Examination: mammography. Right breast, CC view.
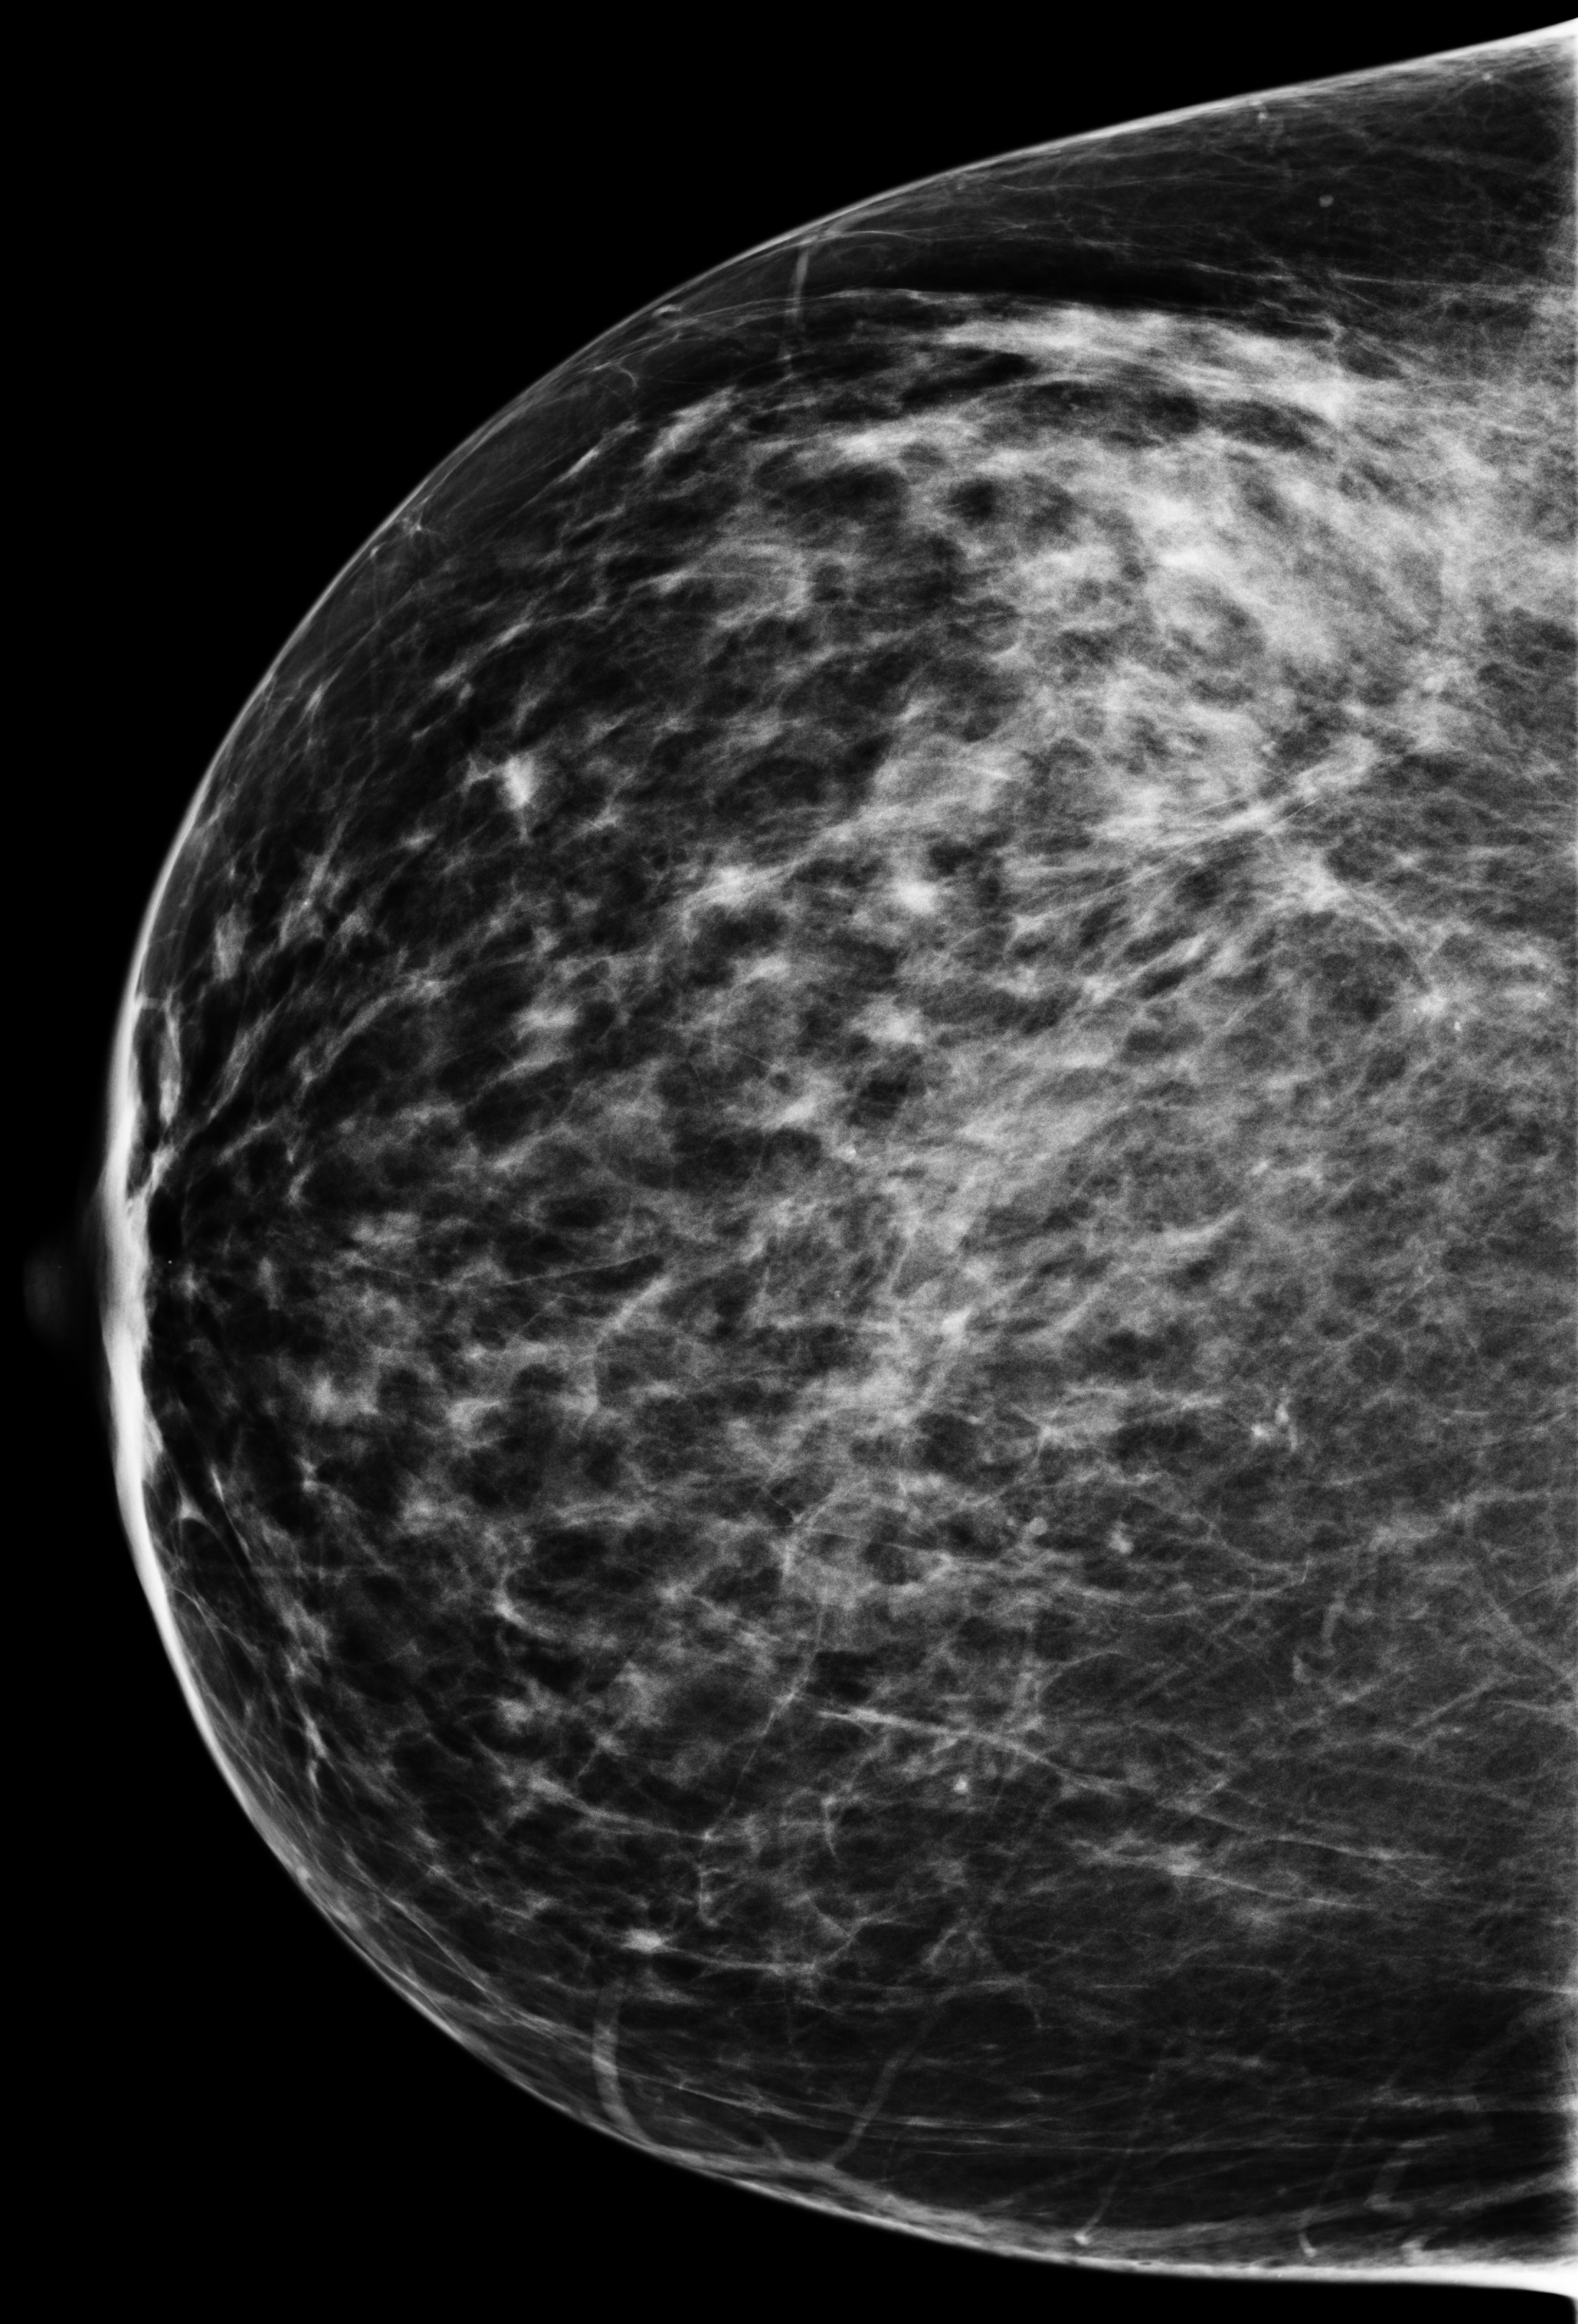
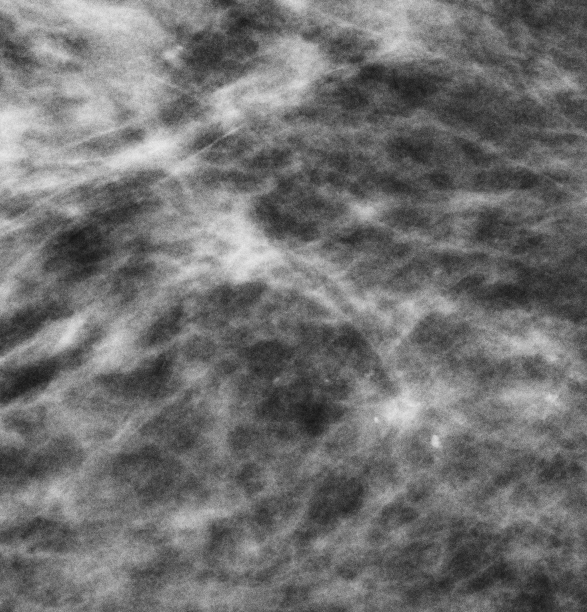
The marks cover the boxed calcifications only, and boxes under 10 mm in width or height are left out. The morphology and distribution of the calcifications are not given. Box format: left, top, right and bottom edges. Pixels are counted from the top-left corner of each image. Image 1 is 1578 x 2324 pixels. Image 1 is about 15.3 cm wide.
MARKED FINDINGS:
The radiologists marked microcalcifications in image 1: {"left": 1366, "top": 940, "right": 1514, "bottom": 1055}.
Size of the box: about 14 x 11 mm (width x height).
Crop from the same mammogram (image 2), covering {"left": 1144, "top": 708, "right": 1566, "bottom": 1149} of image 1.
The marked calcifications lie within {"left": 309, "top": 321, "right": 514, "bottom": 481} in image 2.